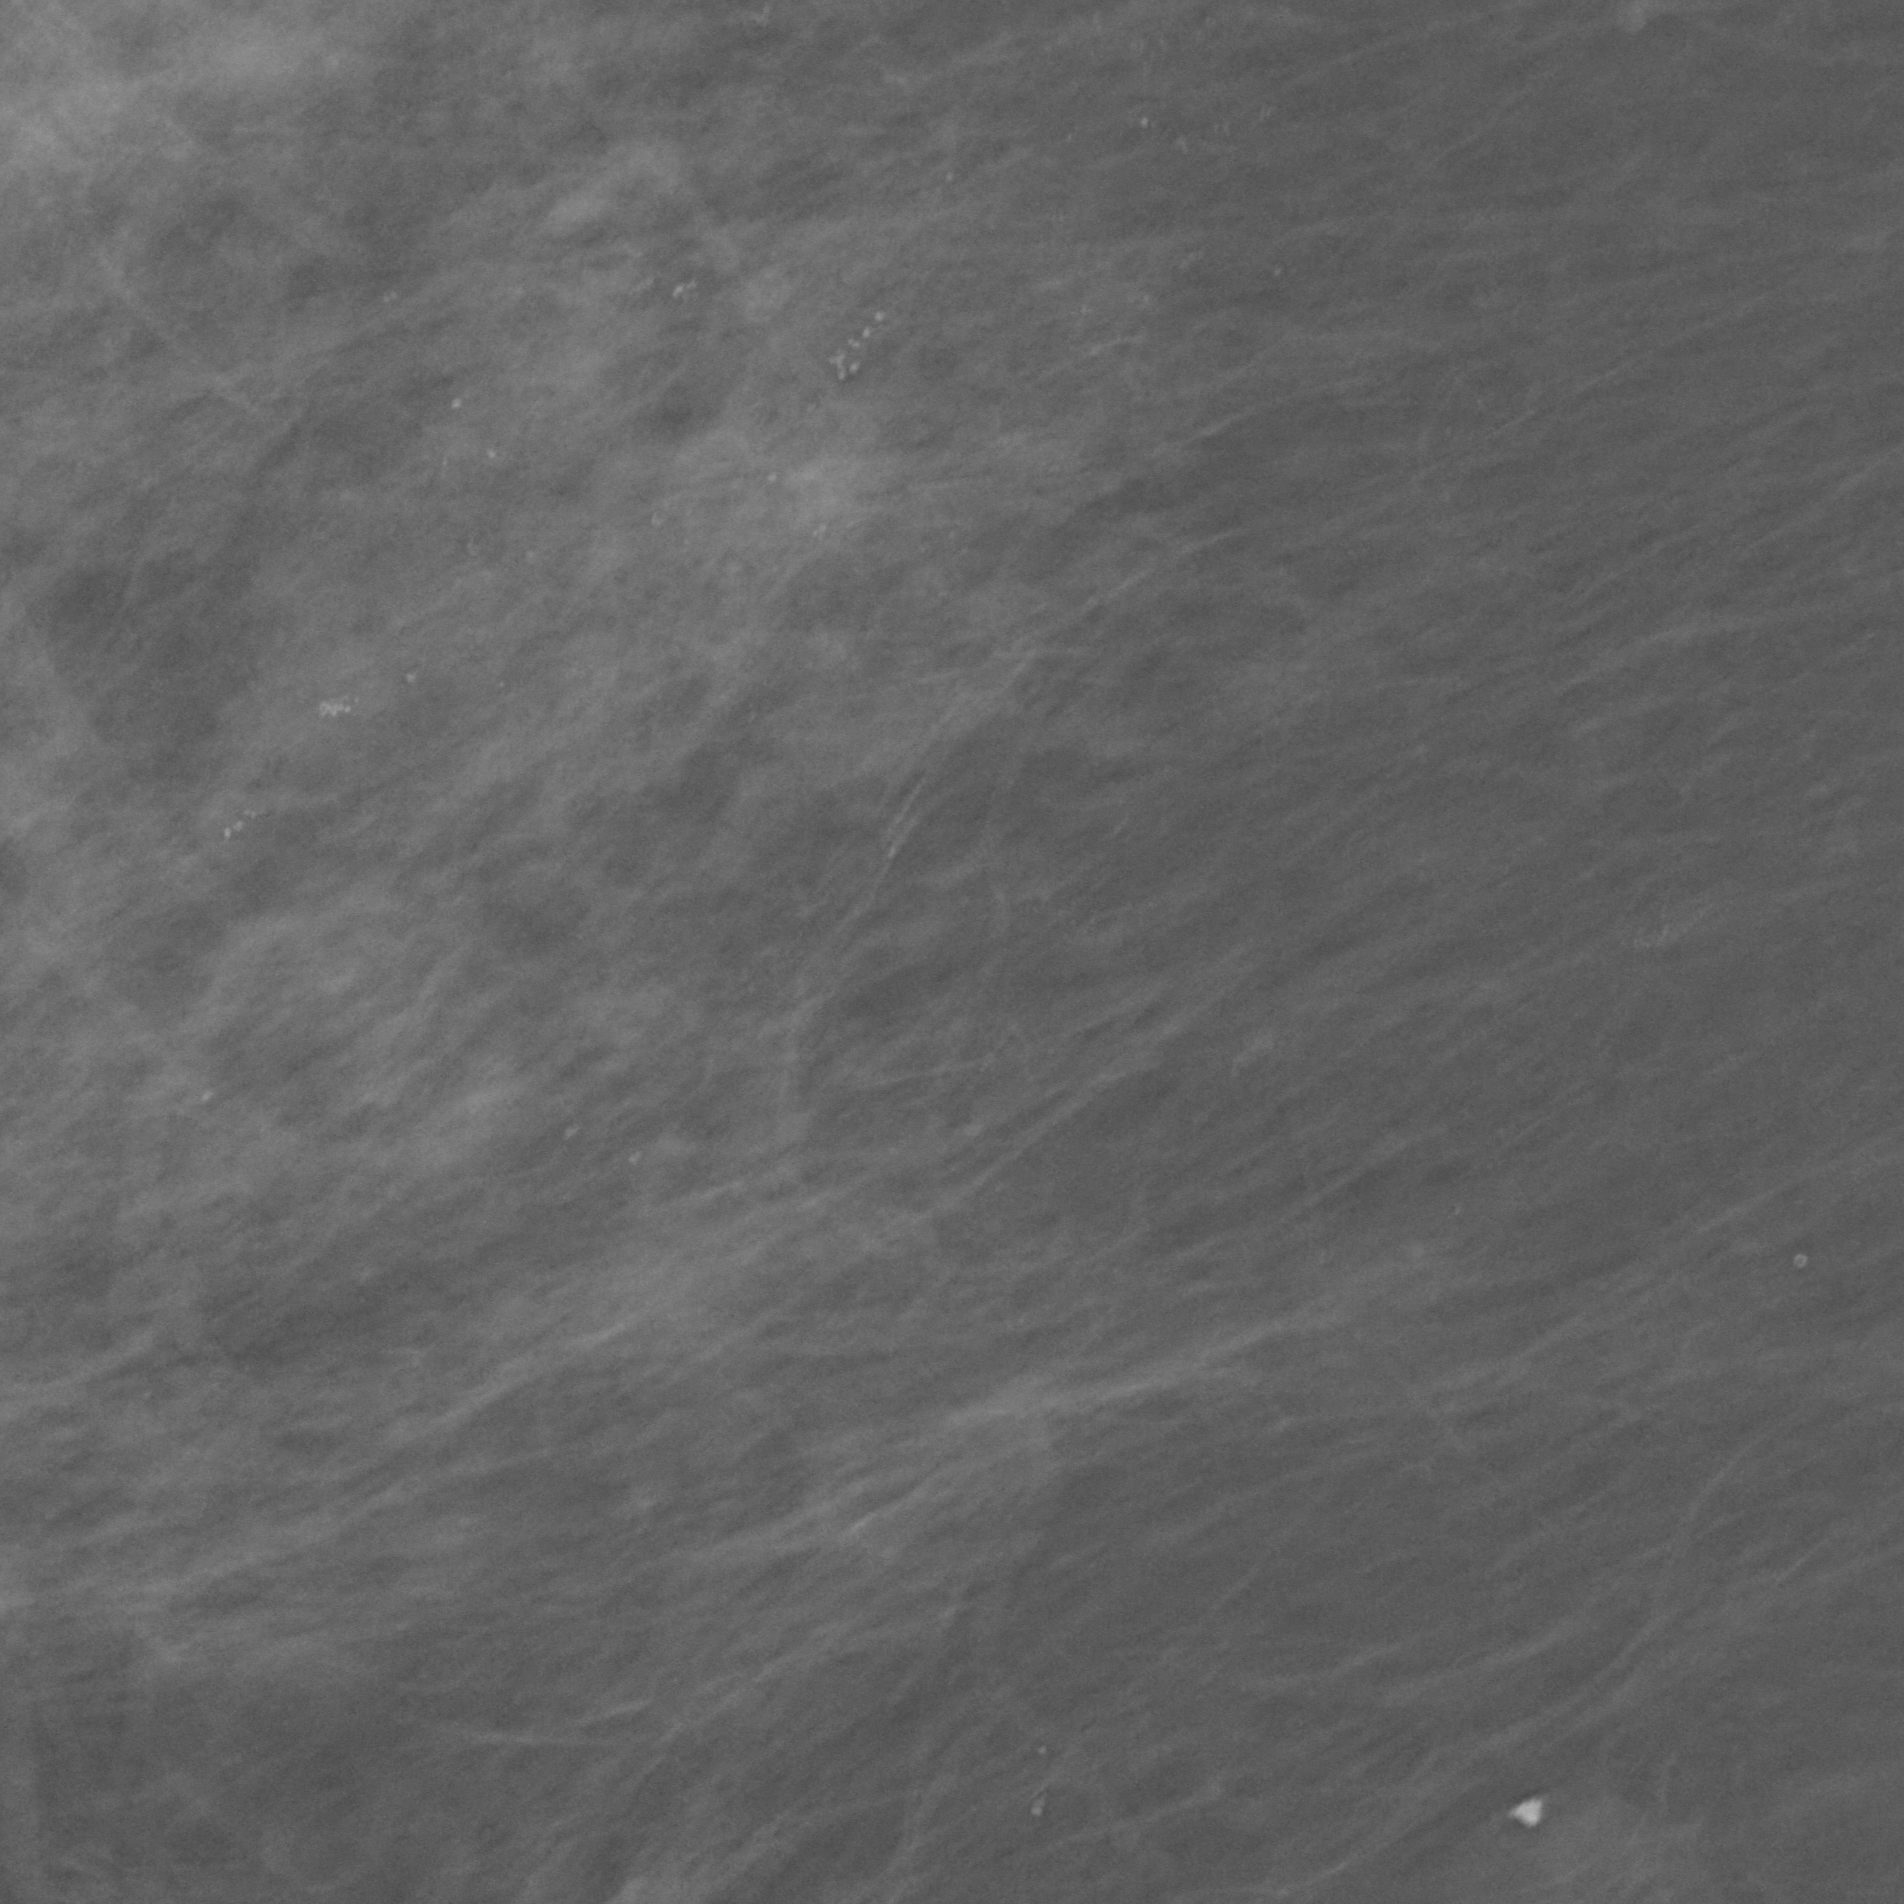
This image is cropped from a mammogram.
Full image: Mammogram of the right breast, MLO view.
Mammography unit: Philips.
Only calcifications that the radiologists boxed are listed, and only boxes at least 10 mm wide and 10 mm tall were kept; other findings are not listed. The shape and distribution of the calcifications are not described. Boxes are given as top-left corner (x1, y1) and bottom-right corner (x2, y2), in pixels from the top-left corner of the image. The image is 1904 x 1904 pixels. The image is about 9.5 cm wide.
Microcalcifications are marked (one box): {"x1": 128, "y1": 116, "x2": 1138, "y2": 951}.
The box measures about 50 x 42 mm (width x height).